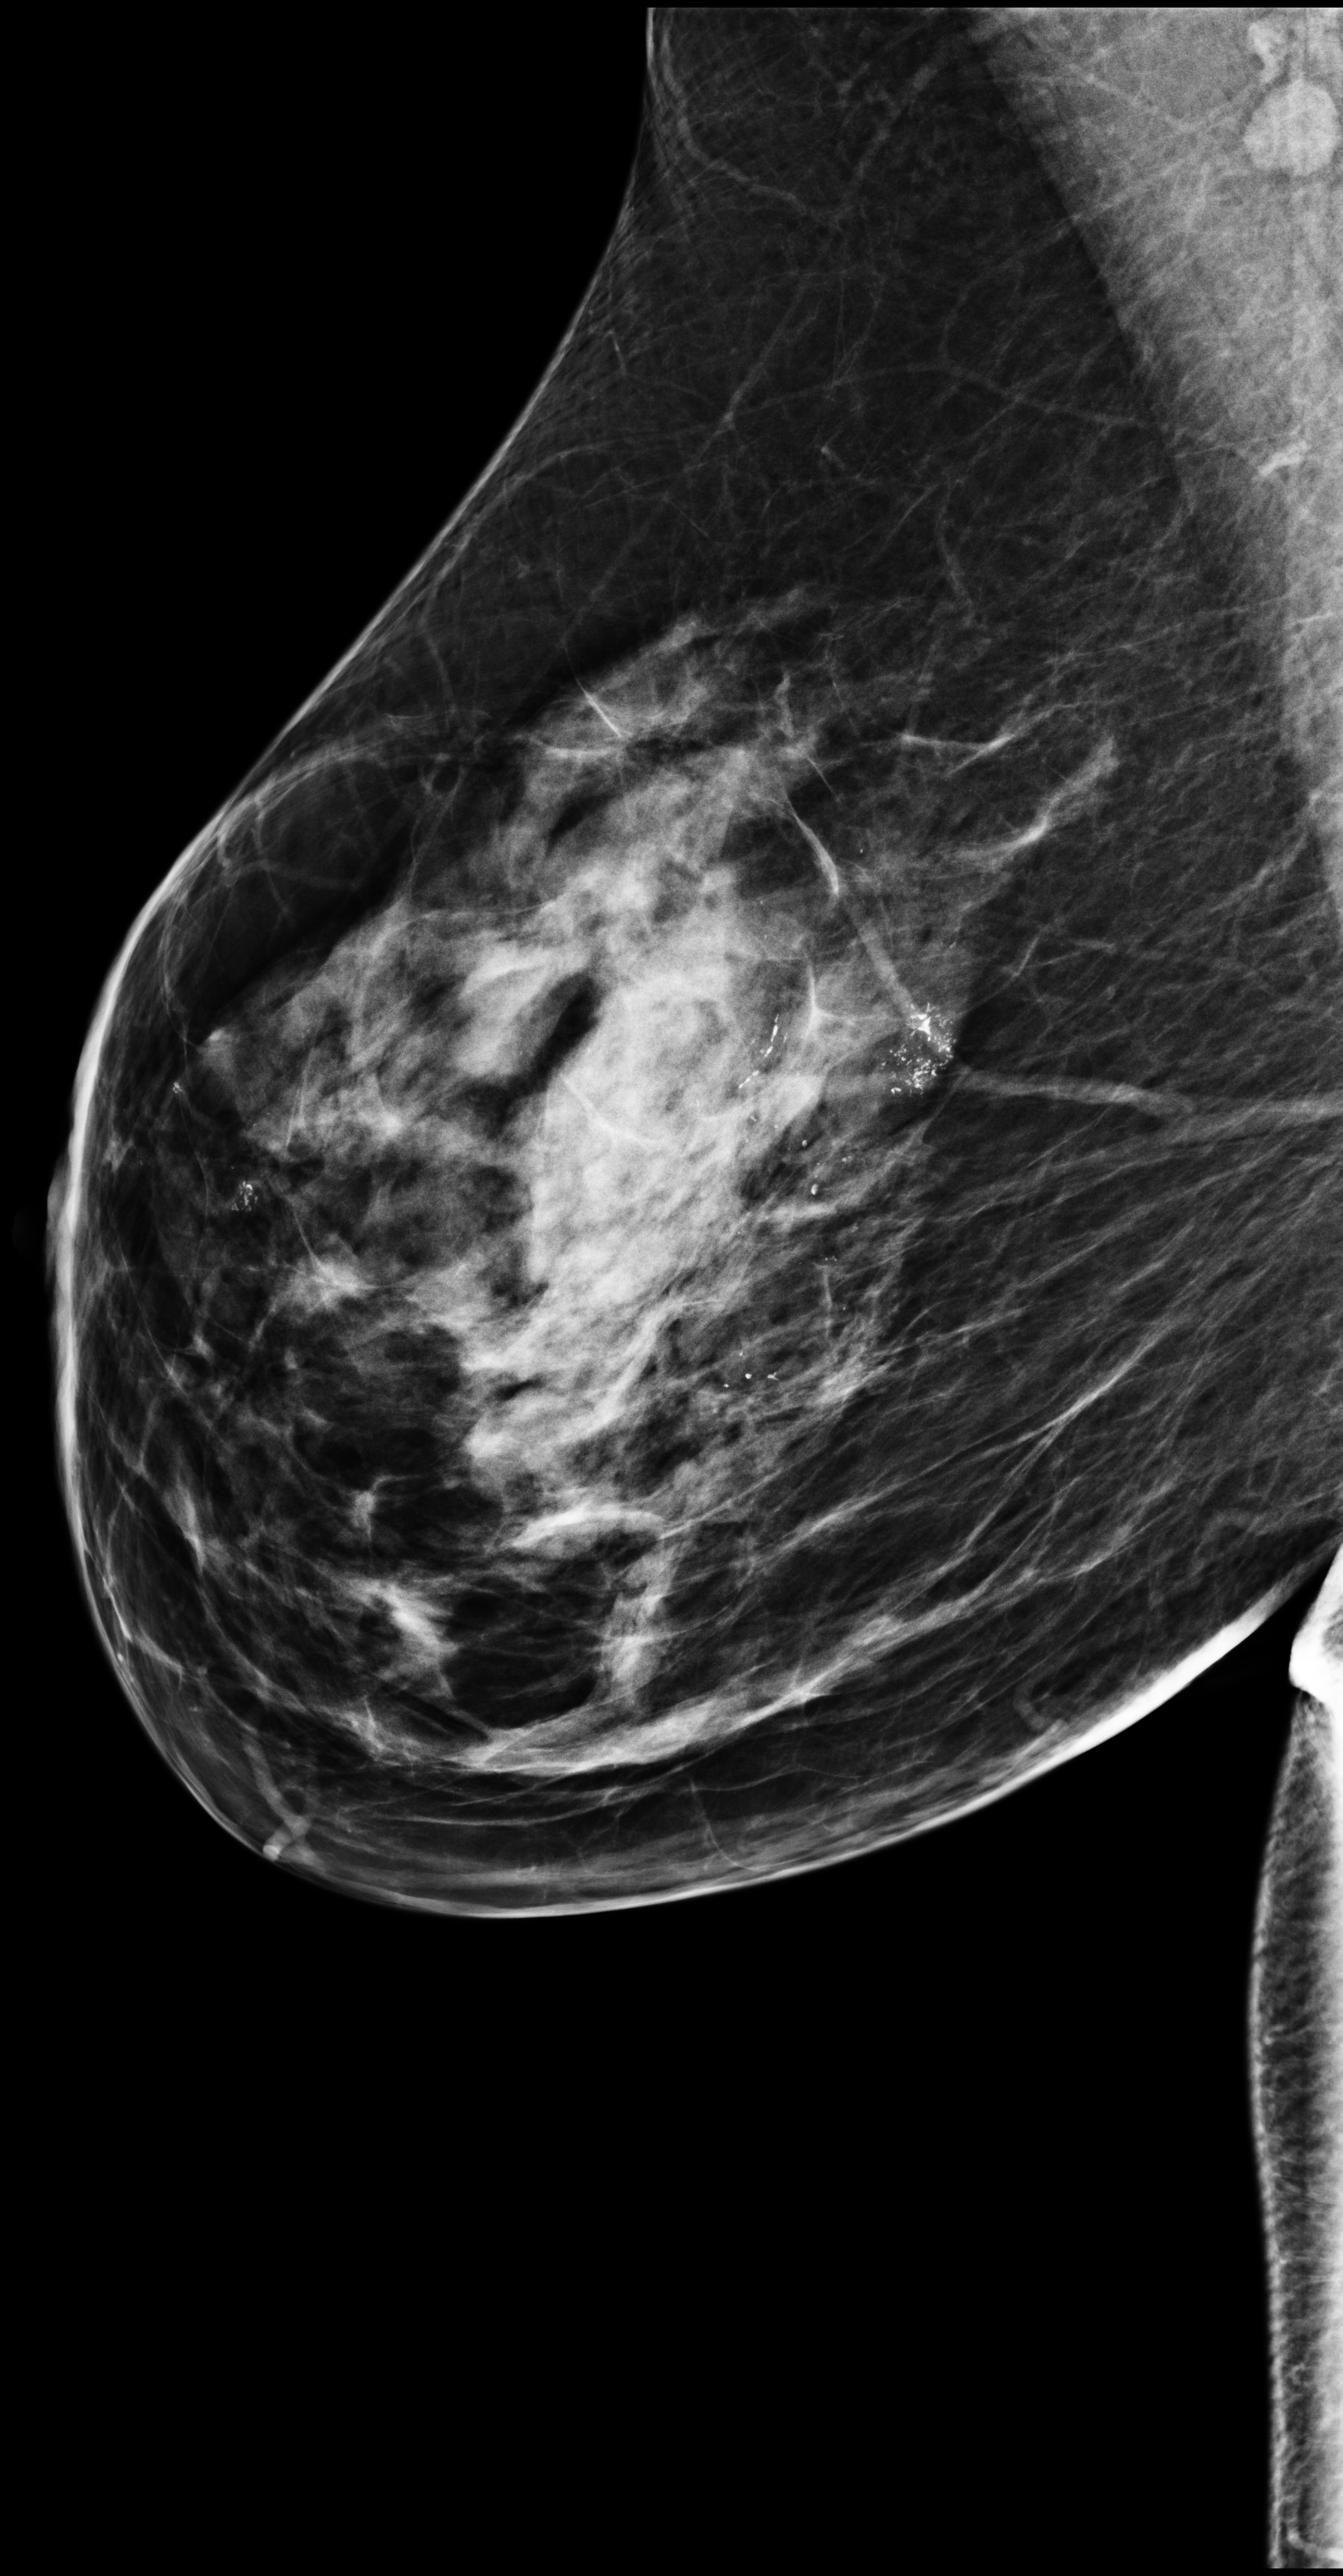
This is the MLO view of the right breast.
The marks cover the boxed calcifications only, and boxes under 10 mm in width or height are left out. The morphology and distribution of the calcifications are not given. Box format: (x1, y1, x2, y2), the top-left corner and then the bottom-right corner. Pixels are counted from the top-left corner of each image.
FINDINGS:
In image 1, two boxes mark calcifications, at (192, 1138, 291, 1234) and (865, 965, 981, 1114).
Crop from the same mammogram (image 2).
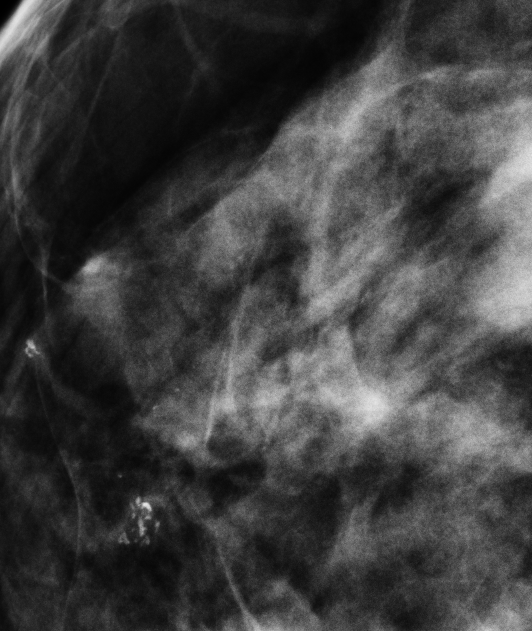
In image 2, one box marks calcifications, at (55, 429, 213, 581).
Image 2 contains the first of the boxes listed for image 1.
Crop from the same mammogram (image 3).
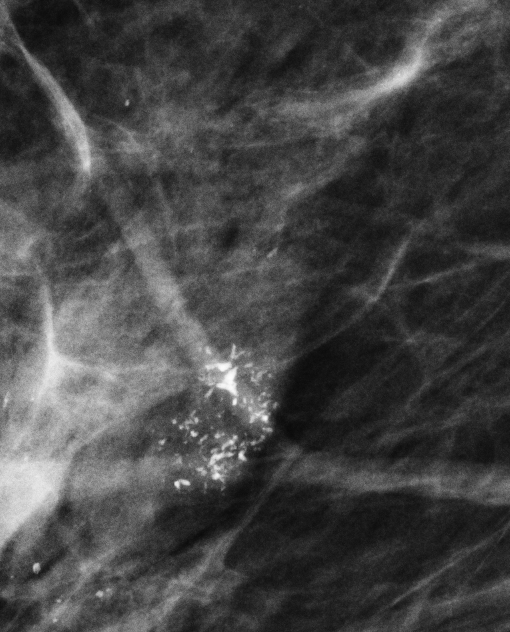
In image 3, the box around the marked calcifications lies at (132, 284, 317, 522).
Image 3 contains the second of the boxes listed for image 1.